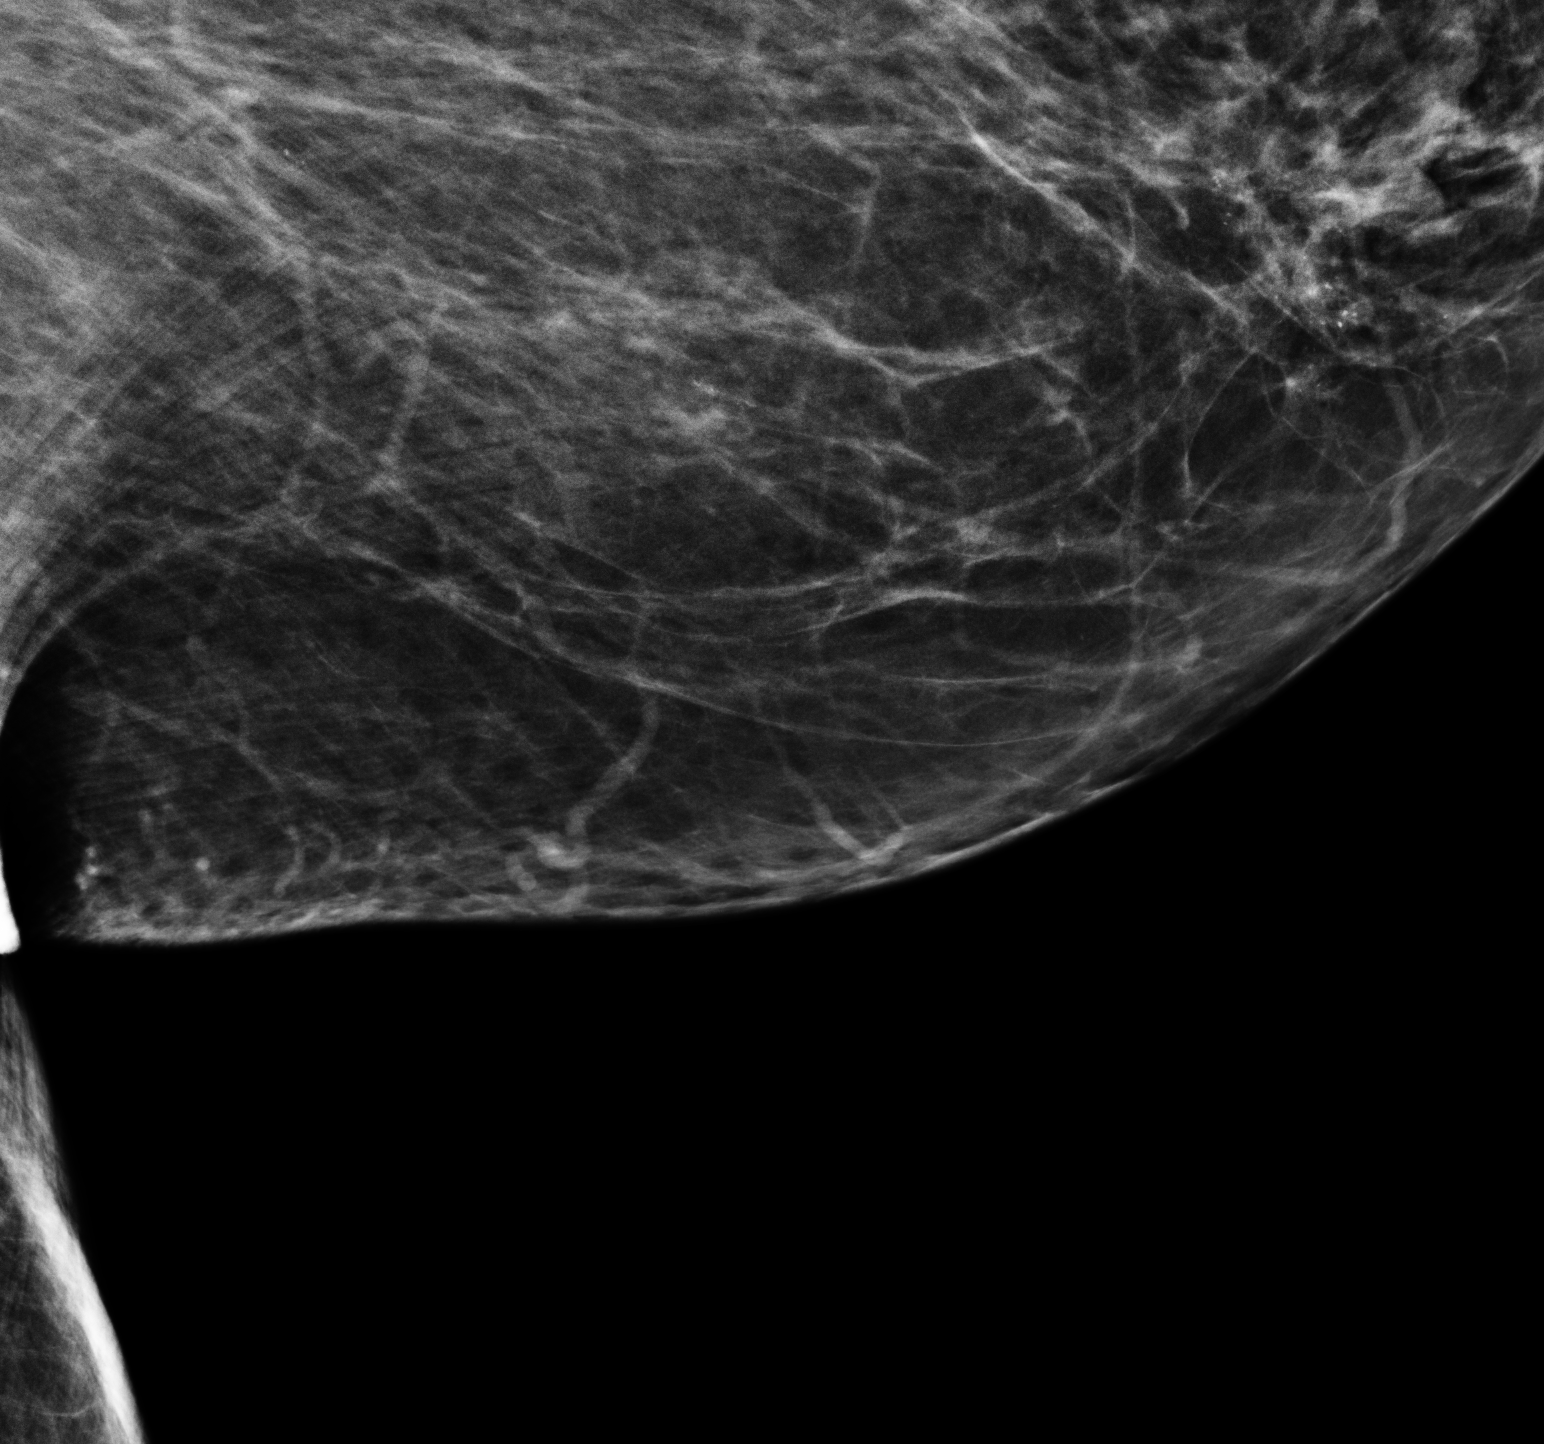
Part of a mammogram, cropped from the full view.
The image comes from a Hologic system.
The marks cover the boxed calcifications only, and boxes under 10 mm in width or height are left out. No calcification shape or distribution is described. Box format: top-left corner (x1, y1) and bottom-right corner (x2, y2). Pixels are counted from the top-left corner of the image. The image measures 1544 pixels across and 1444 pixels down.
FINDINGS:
The radiologists marked calcifications: {"x1": 1139, "y1": 108, "x2": 1511, "y2": 413}.